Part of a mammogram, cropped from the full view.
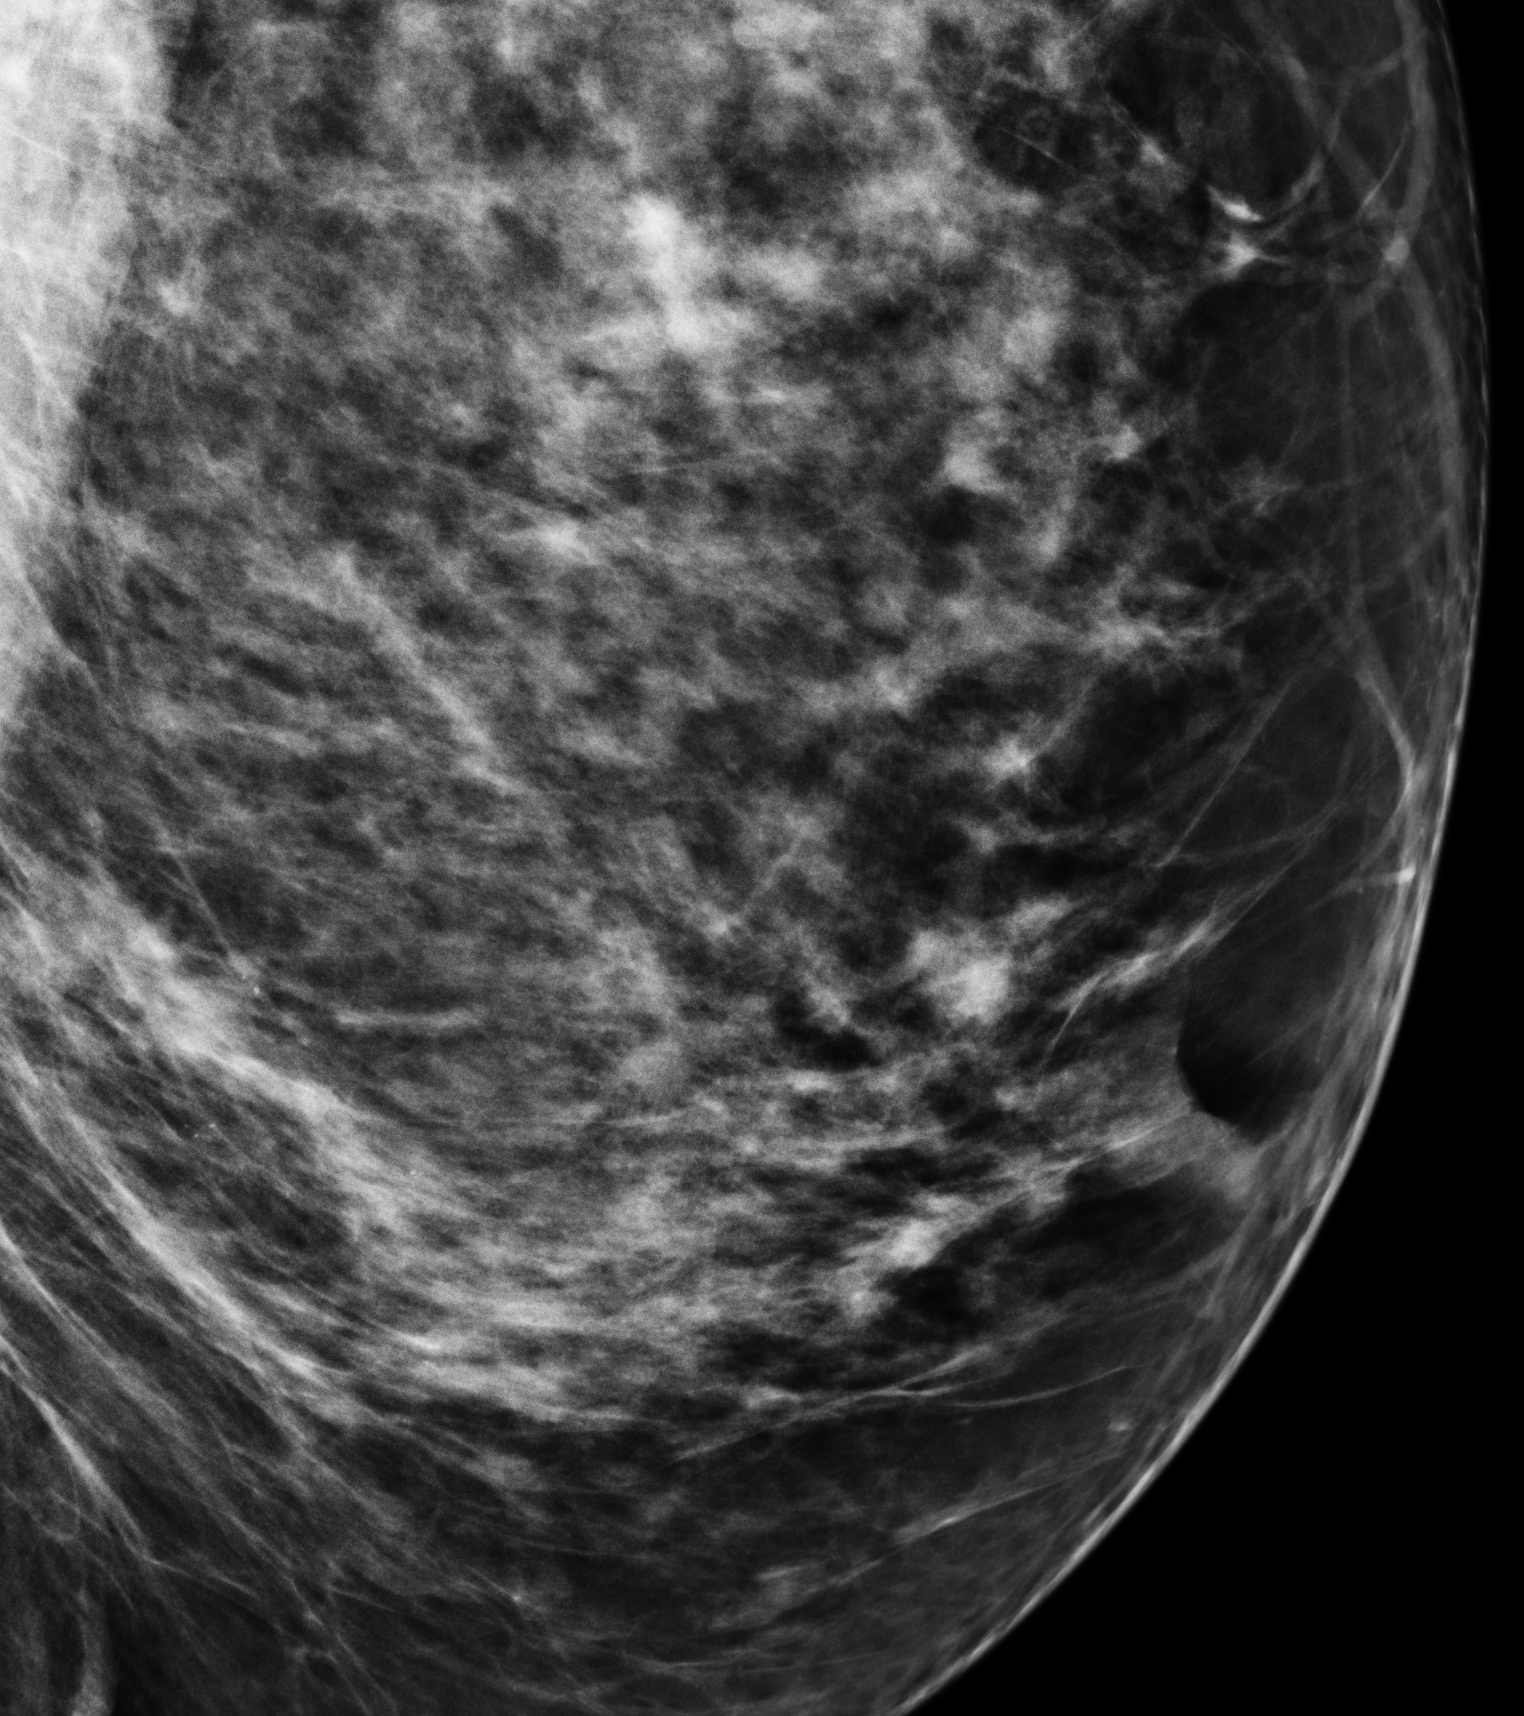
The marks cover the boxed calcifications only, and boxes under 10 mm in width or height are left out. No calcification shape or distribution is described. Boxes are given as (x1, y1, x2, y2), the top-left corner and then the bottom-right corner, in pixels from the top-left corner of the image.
Calcifications are marked (one box): (142, 963, 720, 1408).